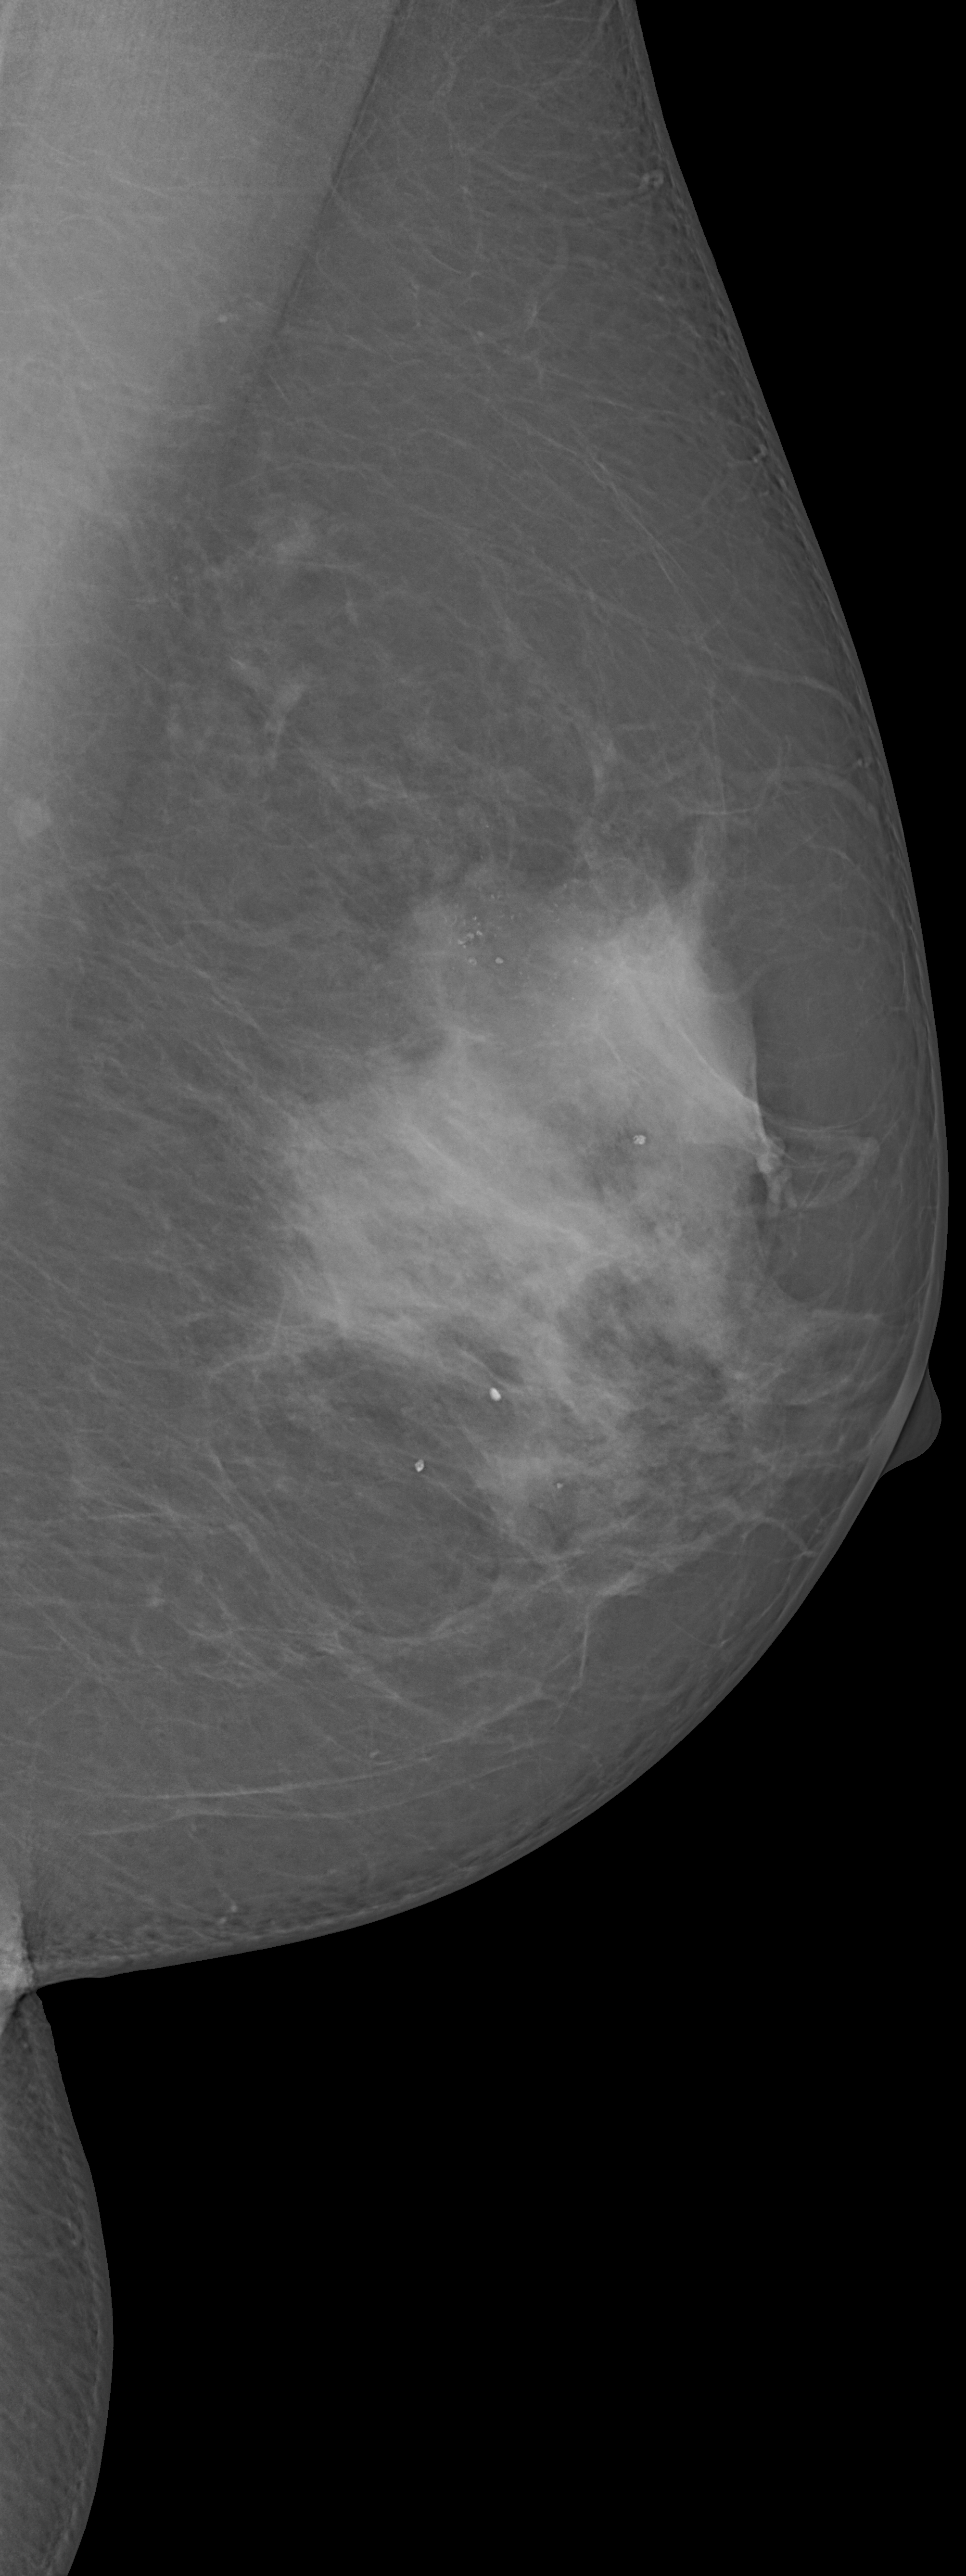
This is the mediolateral oblique view of the left breast.
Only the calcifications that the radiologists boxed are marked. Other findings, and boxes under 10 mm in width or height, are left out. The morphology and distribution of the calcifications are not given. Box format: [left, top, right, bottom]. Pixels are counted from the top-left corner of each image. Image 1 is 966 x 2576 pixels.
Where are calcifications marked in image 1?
In image 1, one box marks calcifications, at [407, 871, 690, 1087].
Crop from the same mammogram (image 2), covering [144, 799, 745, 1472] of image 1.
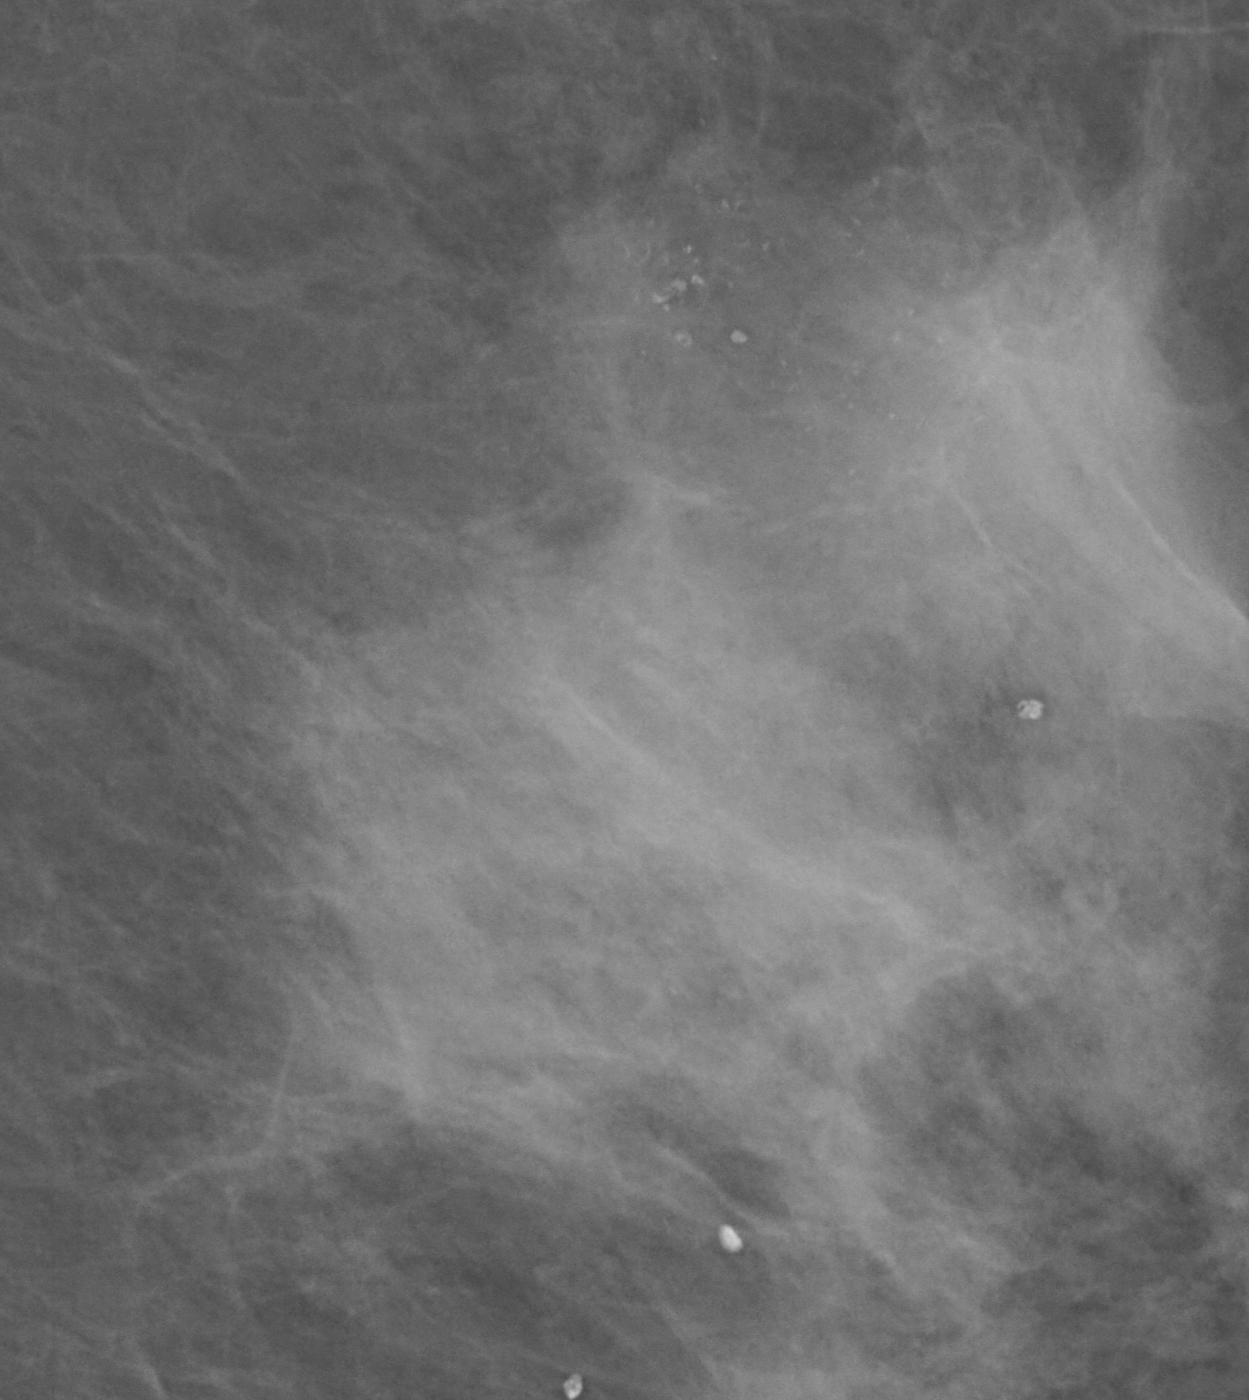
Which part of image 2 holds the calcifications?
Marked in image 2: calcifications, at [546, 150, 1136, 599].